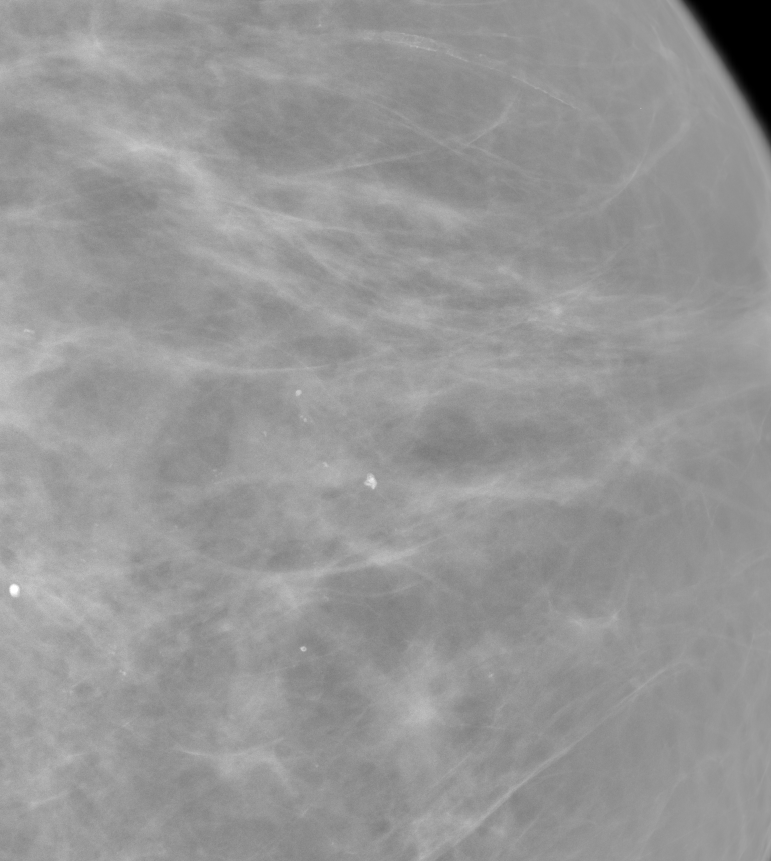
Cropped detail of a digital mammogram.
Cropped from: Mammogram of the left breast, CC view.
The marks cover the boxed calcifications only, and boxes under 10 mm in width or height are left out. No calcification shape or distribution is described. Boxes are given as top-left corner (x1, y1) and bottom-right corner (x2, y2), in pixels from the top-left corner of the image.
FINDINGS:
Calcifications are marked (one box): {"x1": 156, "y1": 336, "x2": 364, "y2": 561}.